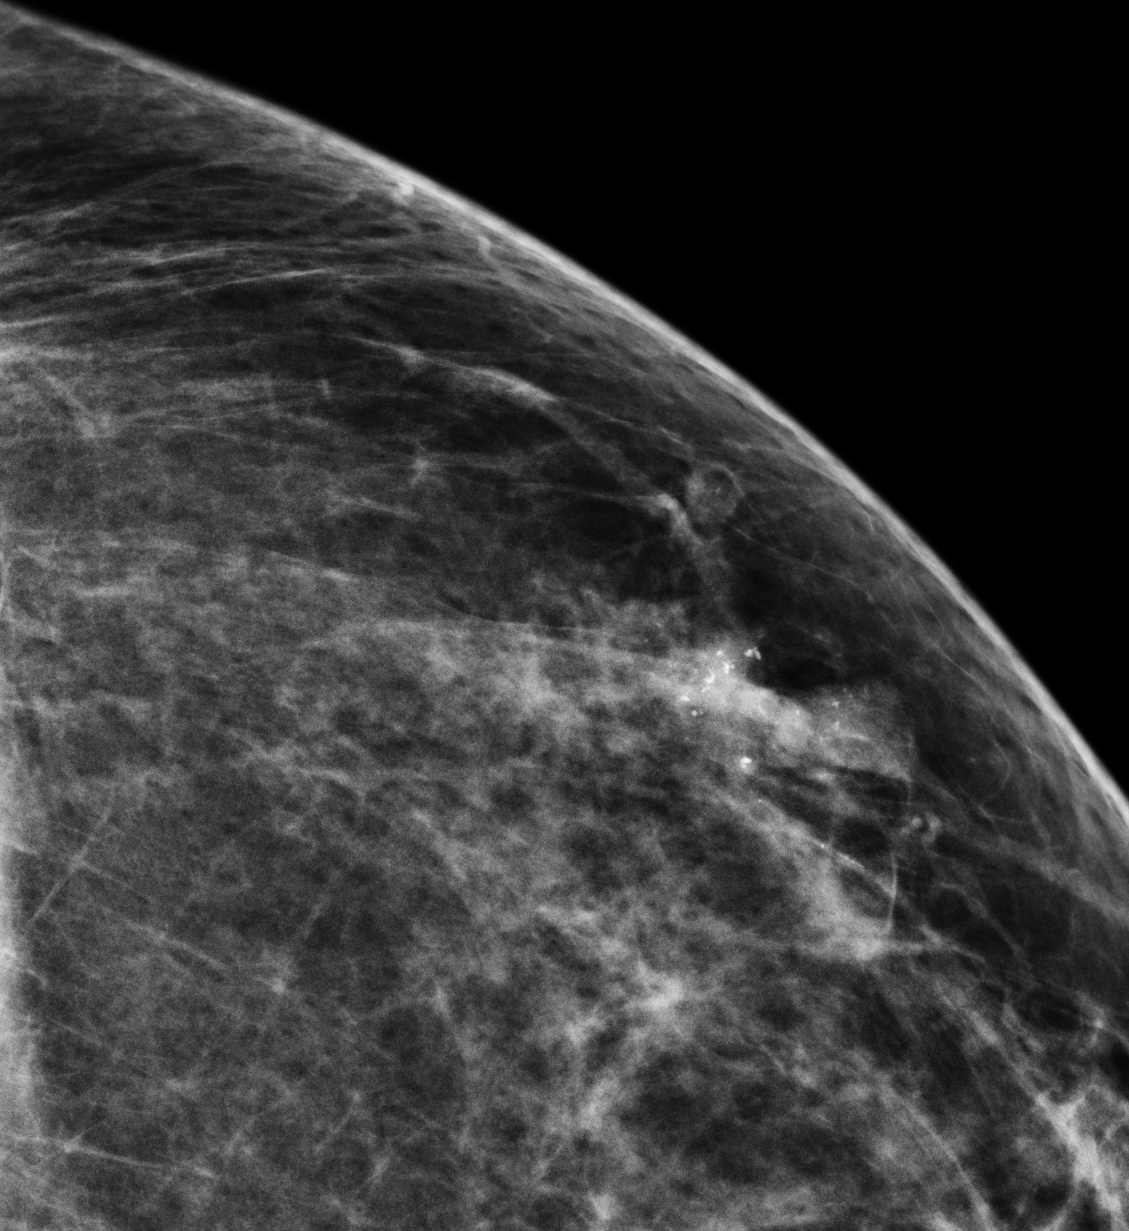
This image is cropped from a mammogram.
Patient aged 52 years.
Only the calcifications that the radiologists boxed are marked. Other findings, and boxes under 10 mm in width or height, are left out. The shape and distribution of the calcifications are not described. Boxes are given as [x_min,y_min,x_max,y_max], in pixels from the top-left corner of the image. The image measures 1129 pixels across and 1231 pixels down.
In the image, one box marks microcalcifications, at [636,556,939,859].